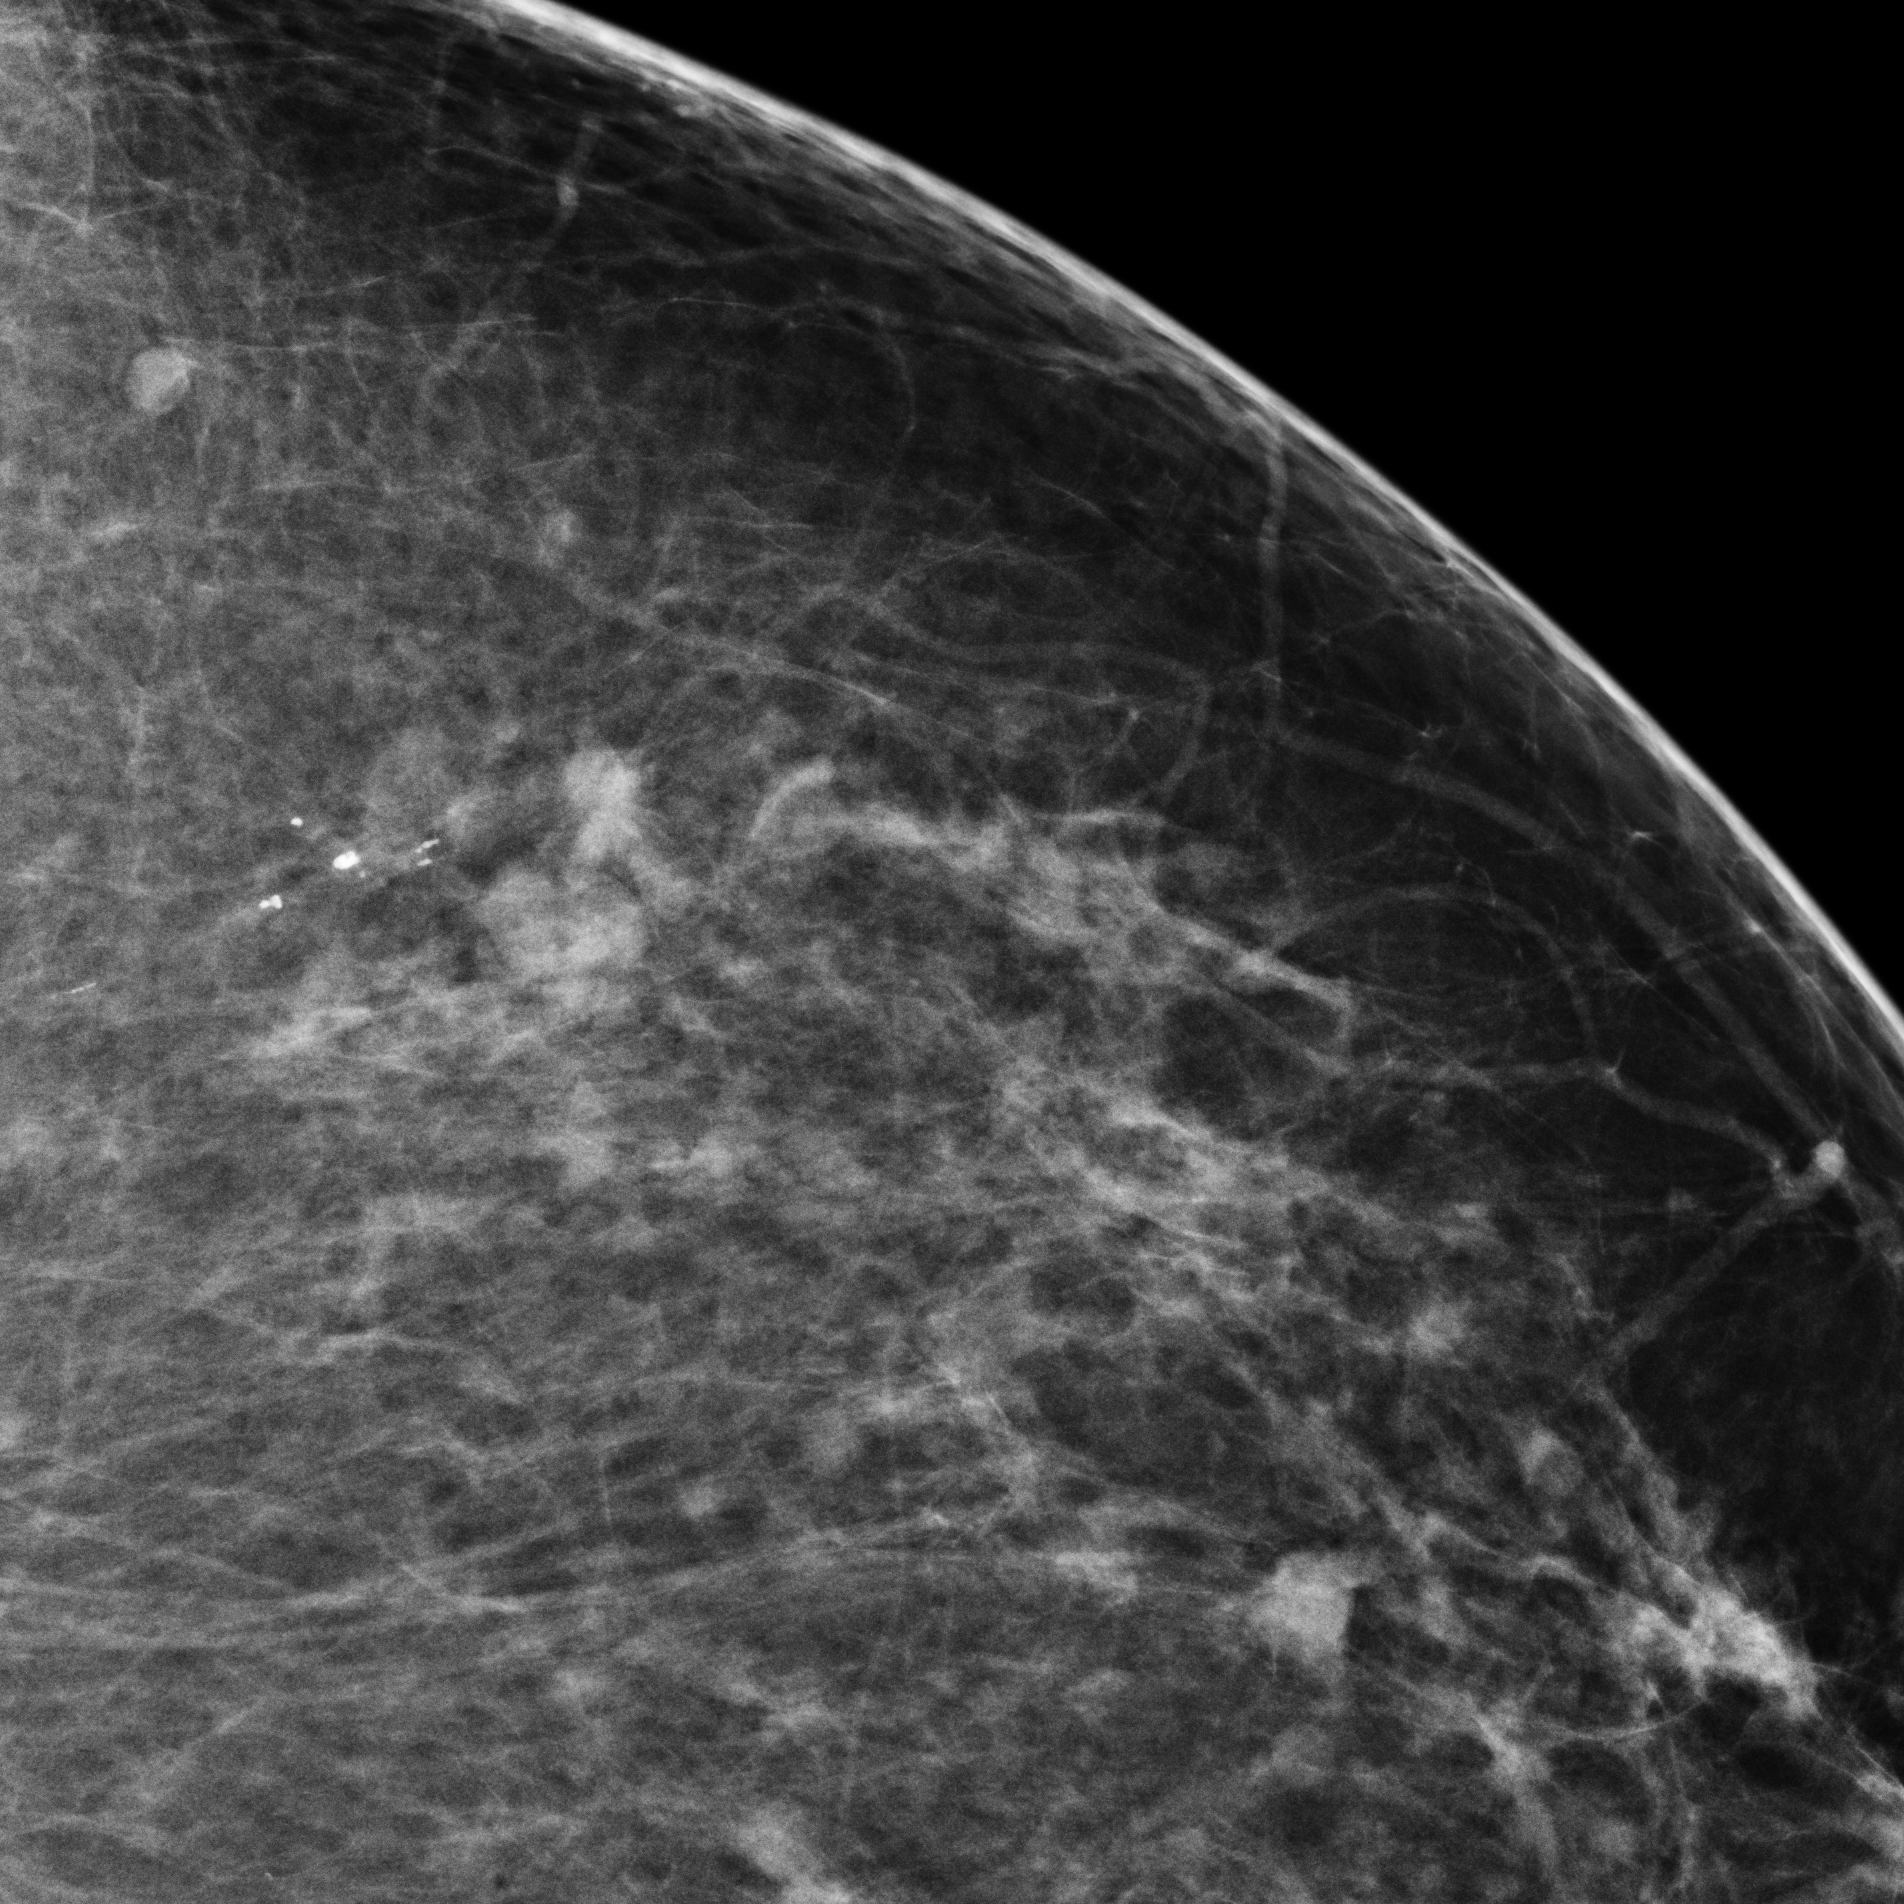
Part of a mammogram, cropped from the full view.
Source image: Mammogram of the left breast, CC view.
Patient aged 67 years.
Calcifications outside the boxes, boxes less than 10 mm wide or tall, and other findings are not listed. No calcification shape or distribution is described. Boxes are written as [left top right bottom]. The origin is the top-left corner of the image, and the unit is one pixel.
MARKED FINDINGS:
Marked: calcifications, at [42 733 692 1047].